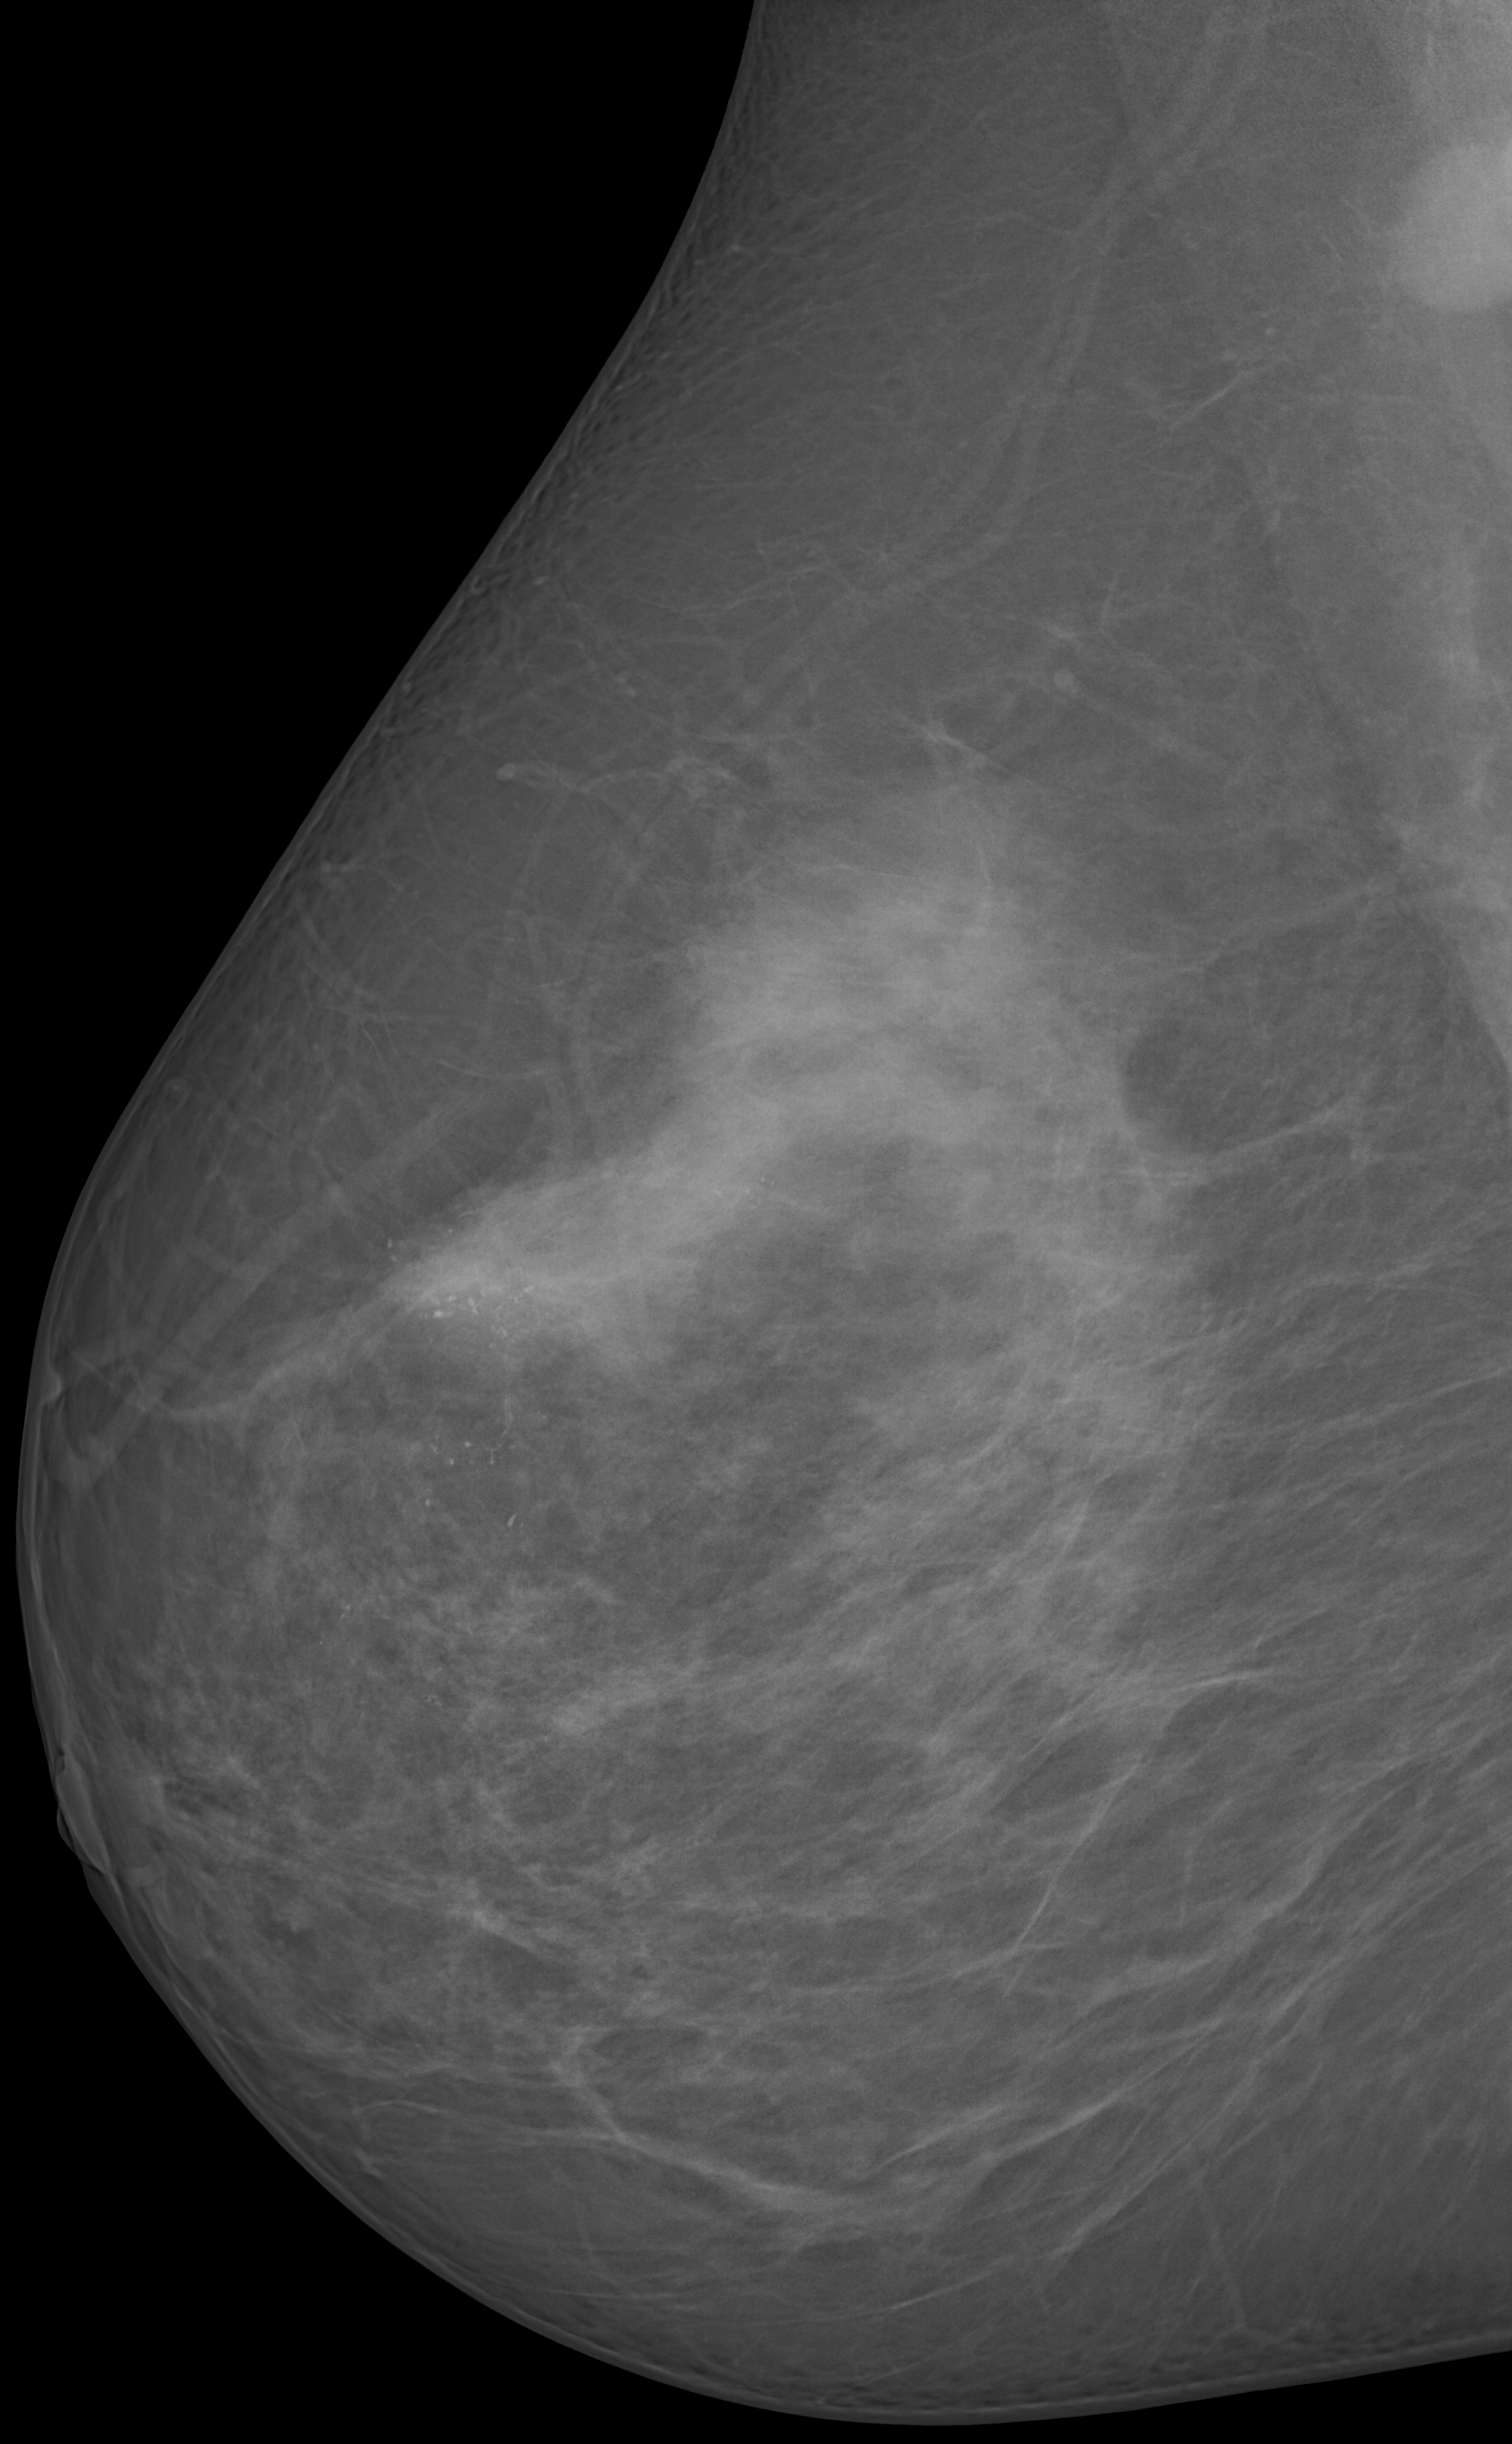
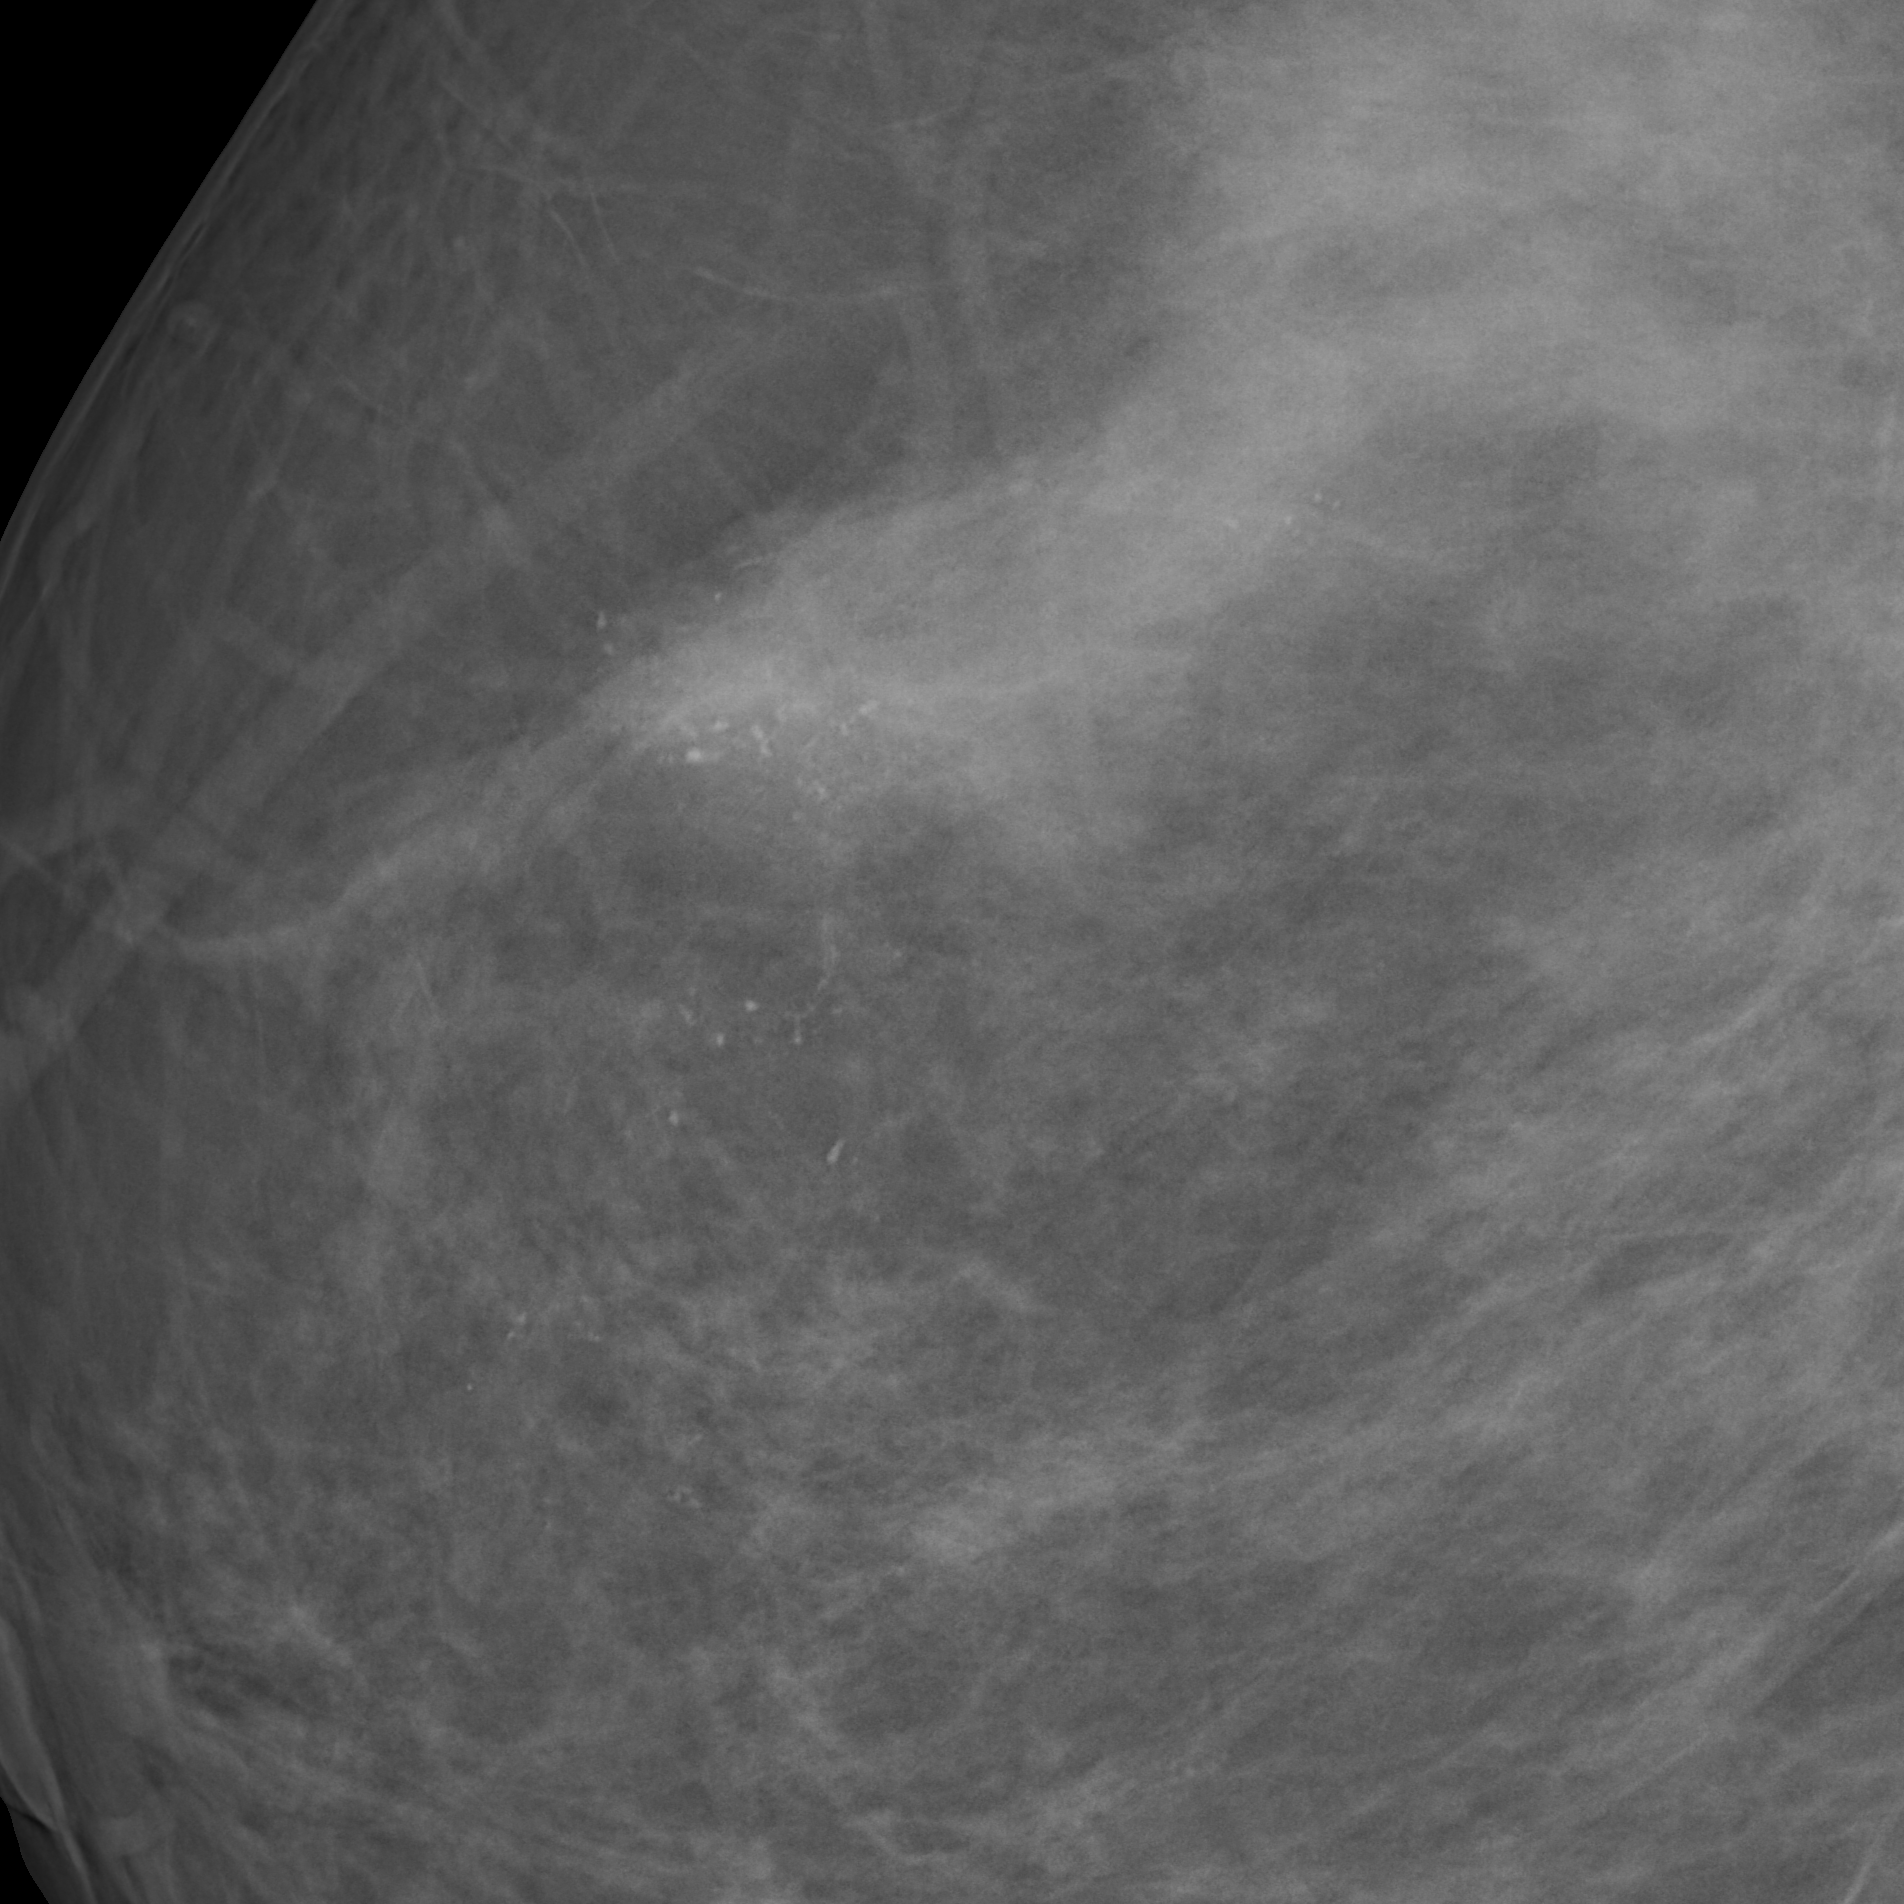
Mammogram of the right breast, mediolateral oblique (MLO) view.
Acquired on a Philips unit.
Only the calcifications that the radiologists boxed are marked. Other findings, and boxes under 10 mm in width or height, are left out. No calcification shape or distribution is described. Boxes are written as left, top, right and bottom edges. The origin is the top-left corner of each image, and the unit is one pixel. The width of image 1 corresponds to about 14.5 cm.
The radiologists marked calcifications in image 1: (left=315, top=1178, right=793, bottom=1734).
The box measures about 46 x 53 mm (width x height).
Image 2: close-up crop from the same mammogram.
In image 2, the box around the marked calcifications lies at (left=457, top=494, right=1376, bottom=1562).